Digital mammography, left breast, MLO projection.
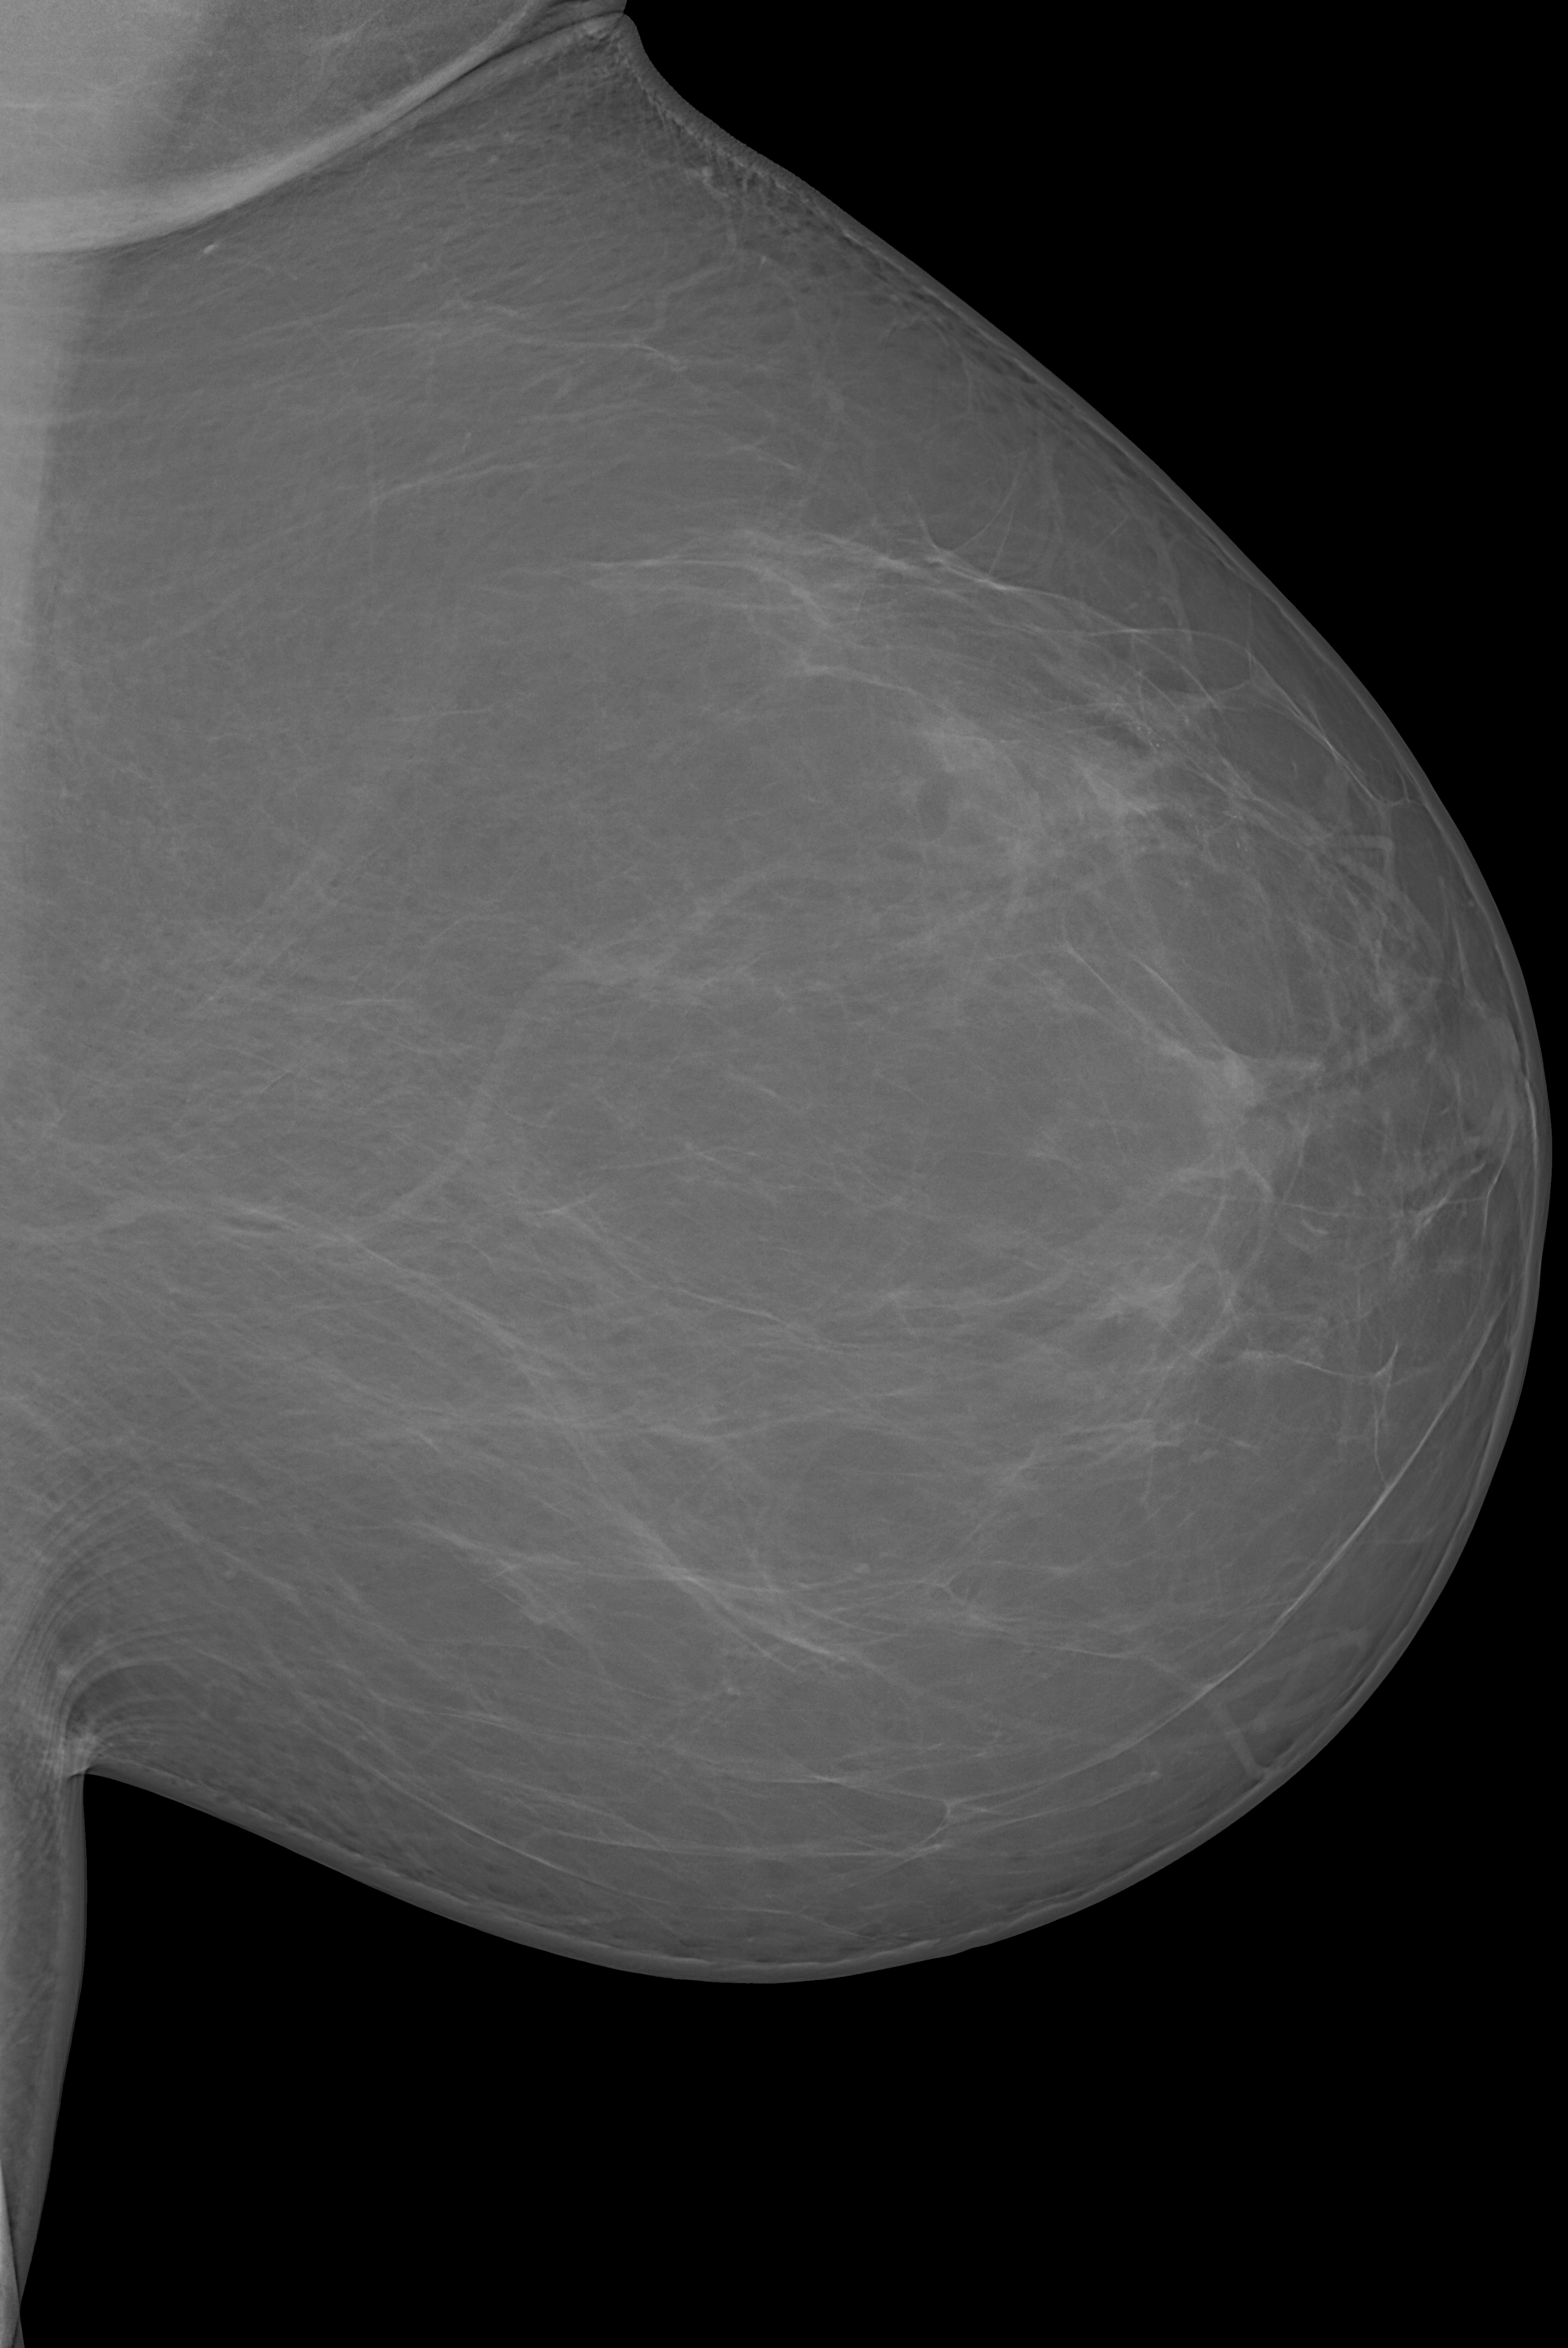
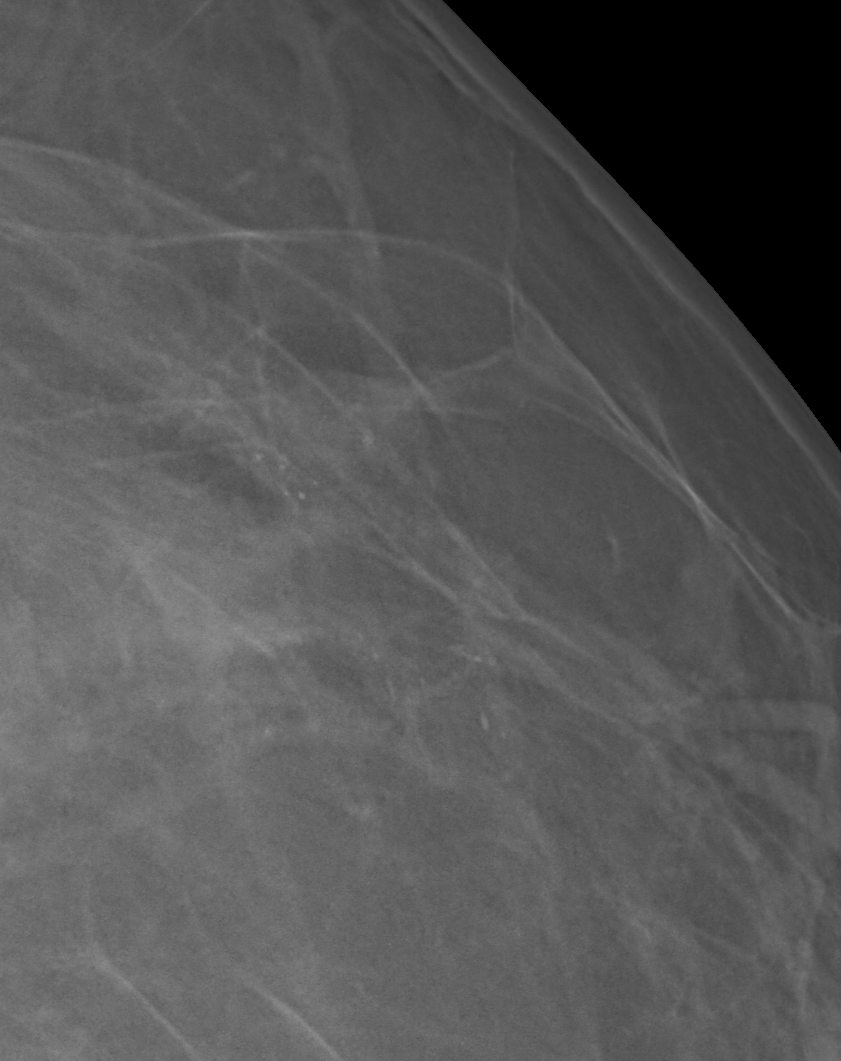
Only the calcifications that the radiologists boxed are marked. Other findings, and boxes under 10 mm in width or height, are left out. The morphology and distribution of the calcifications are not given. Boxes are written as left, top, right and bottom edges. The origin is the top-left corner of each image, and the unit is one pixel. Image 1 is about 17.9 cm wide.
Microcalcifications are marked in image 1 (one box): {"left": 1071, "top": 681, "right": 1279, "bottom": 875}.
The box measures about 24 x 22 mm (width x height).
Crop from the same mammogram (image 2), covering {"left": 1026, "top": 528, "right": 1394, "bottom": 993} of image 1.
The marked calcifications lie within {"left": 104, "top": 349, "right": 579, "bottom": 791} in image 2.